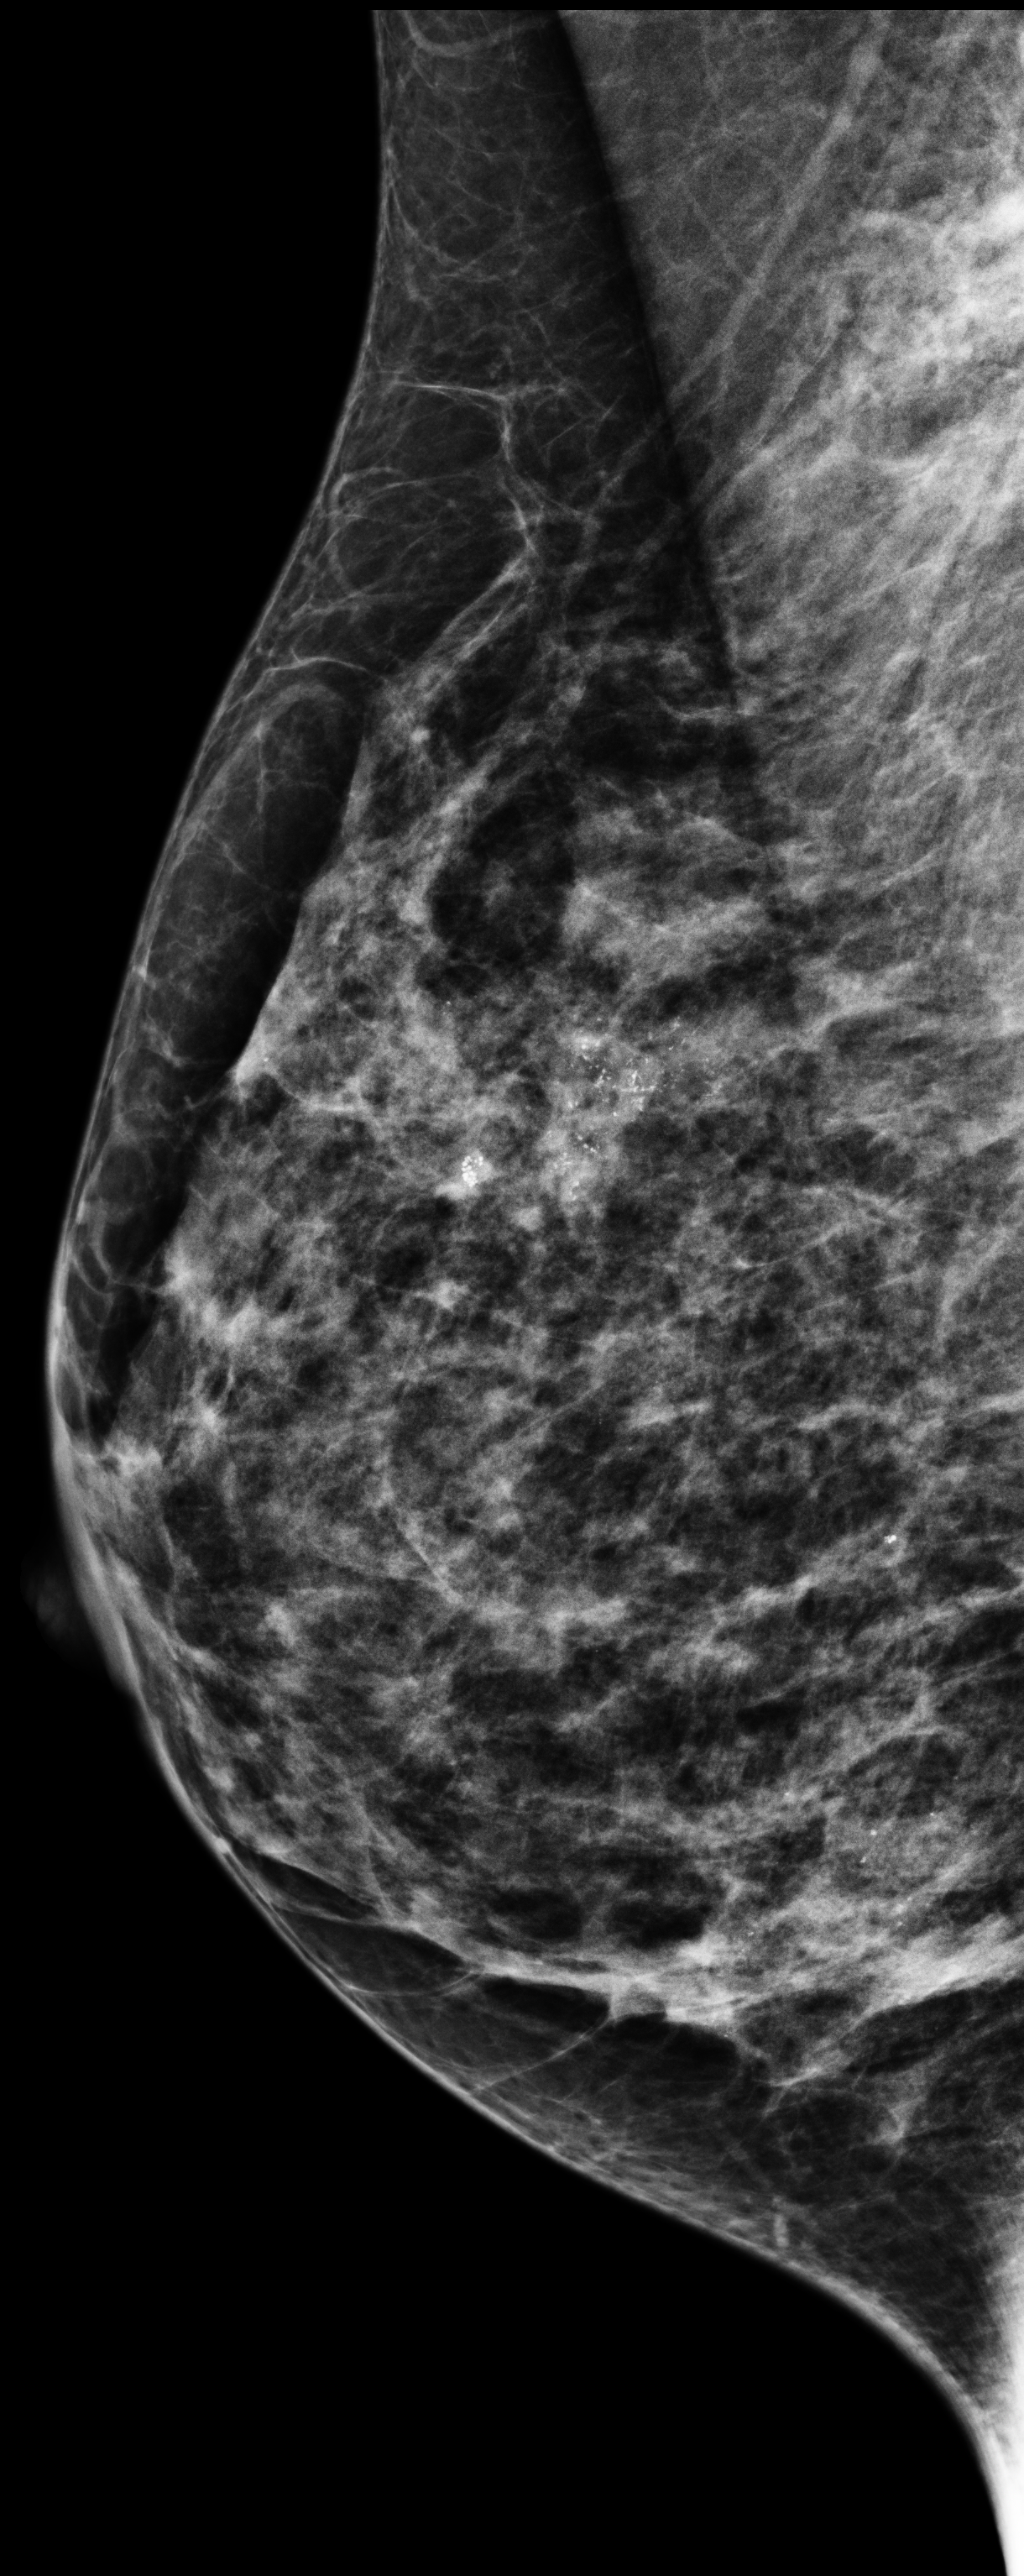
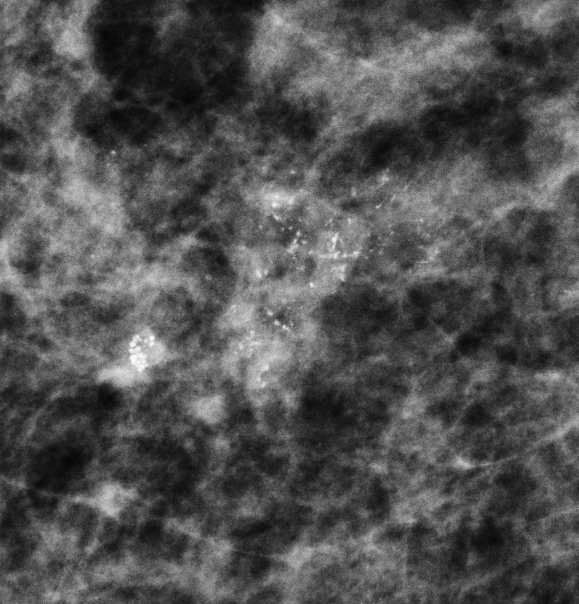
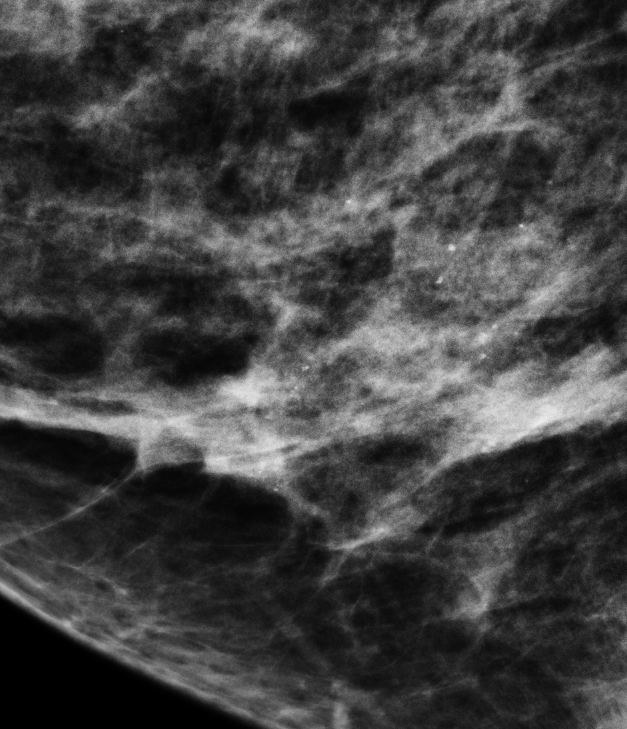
Digital mammography, right breast, mediolateral oblique projection.
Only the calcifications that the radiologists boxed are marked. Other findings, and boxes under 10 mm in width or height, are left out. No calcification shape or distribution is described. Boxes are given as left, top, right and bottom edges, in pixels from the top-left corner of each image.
The radiologists marked calcifications in image 1: (left=457, top=1000, right=741, bottom=1200) and (left=680, top=1801, right=990, bottom=1985).
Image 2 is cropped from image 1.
Within this crop (image 2) the box around the marked calcifications lies at (left=123, top=149, right=462, bottom=387).
Image 2 contains the first of the boxes listed for image 1.
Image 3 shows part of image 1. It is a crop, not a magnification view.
Within this crop (image 3) the box around the marked calcifications lies at (left=221, top=210, right=590, bottom=429).
Image 3 contains the second of the boxes listed for image 1.